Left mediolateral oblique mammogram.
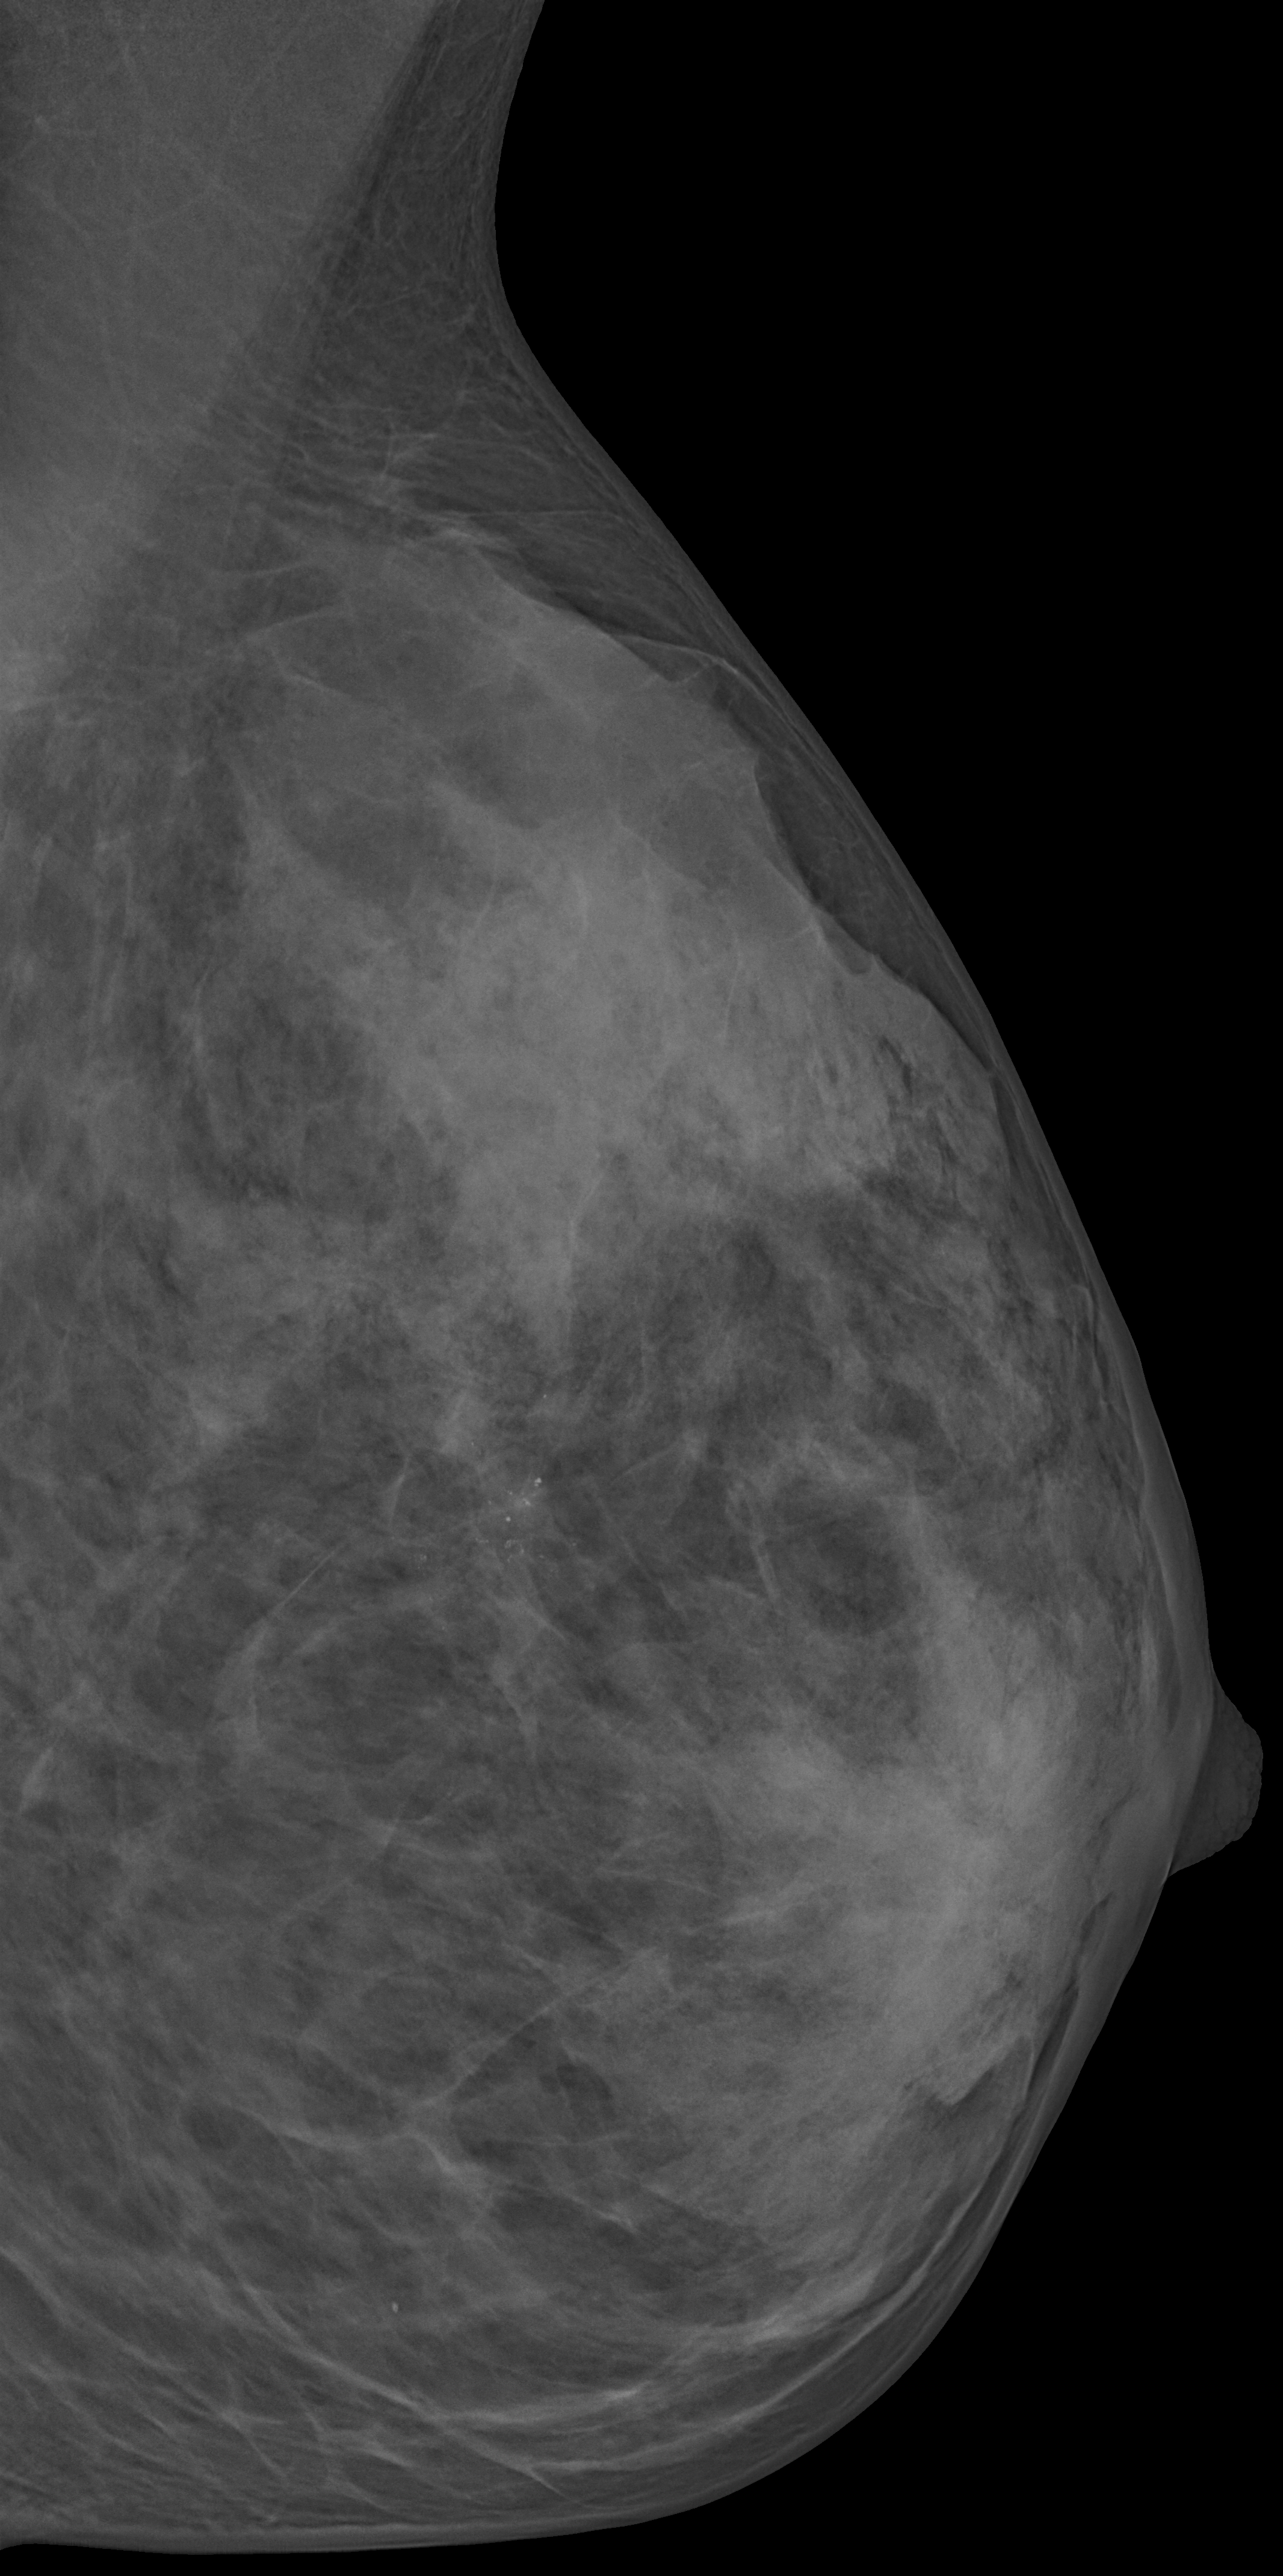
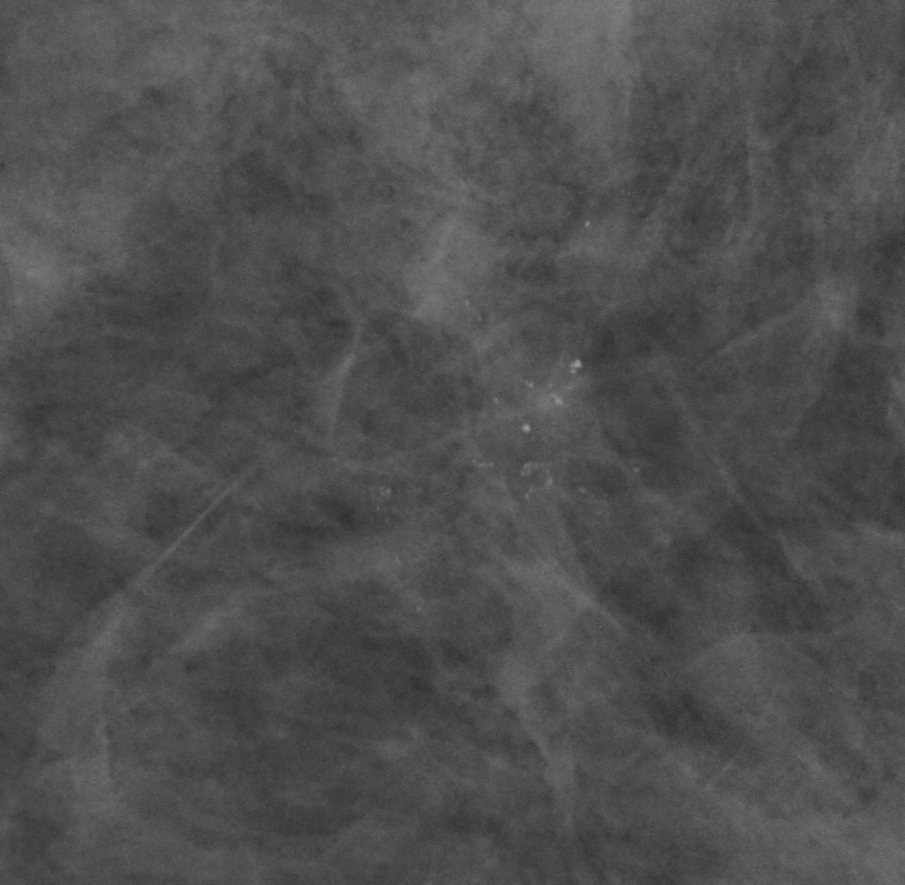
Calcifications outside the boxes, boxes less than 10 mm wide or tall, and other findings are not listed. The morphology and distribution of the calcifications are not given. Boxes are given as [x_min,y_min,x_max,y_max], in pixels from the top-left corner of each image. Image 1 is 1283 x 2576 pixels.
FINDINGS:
Marked in image 1: calcifications, at [423,1459,562,1623].
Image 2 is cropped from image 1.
Calcifications are marked in image 2 (one box): [385,328,616,600].